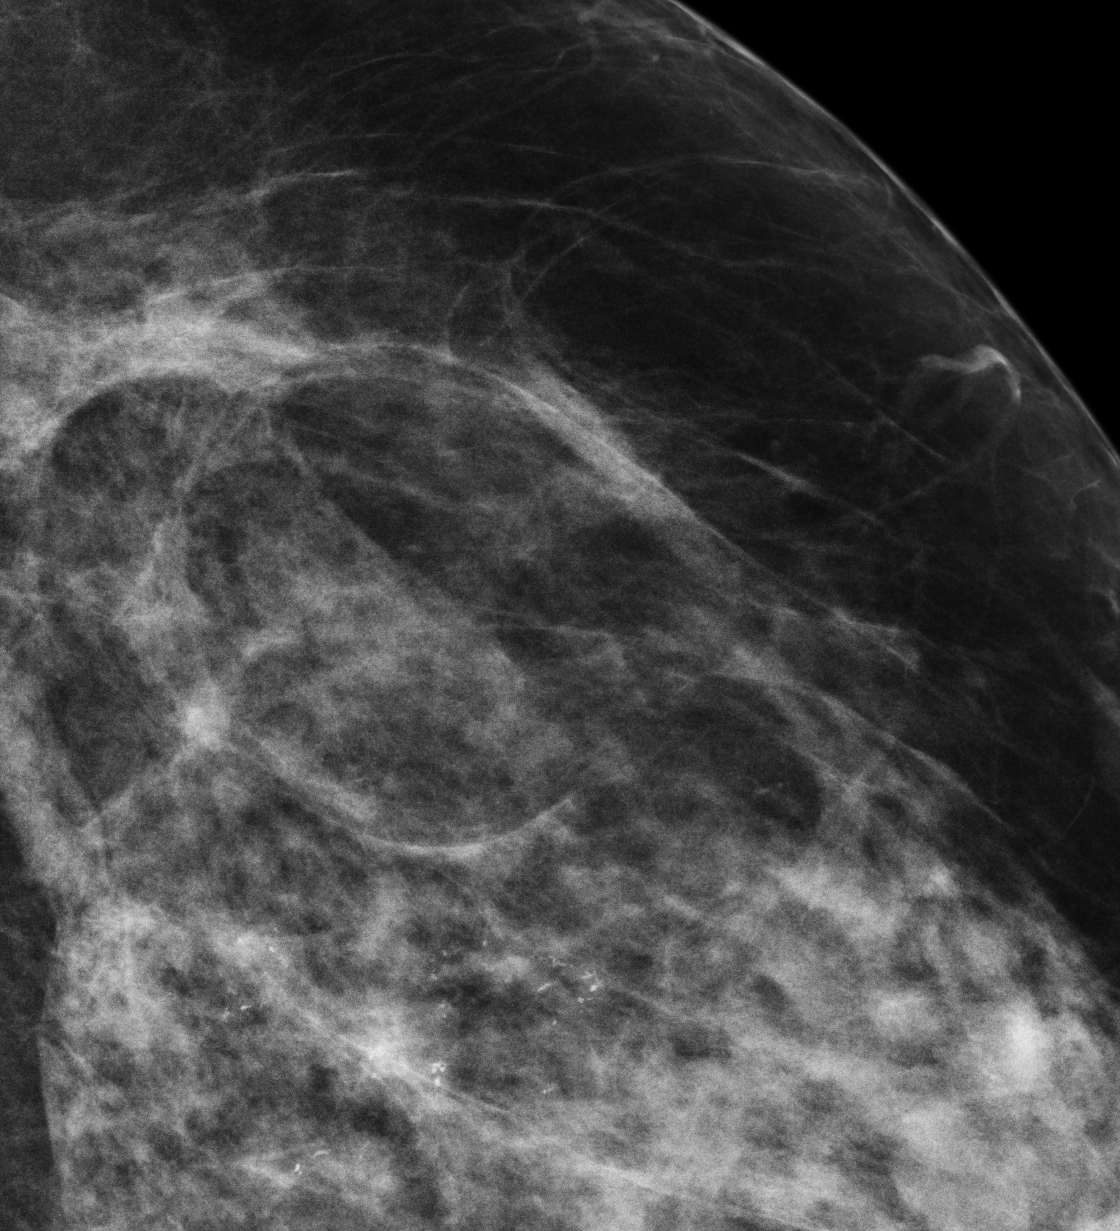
This image is cropped from a mammogram.
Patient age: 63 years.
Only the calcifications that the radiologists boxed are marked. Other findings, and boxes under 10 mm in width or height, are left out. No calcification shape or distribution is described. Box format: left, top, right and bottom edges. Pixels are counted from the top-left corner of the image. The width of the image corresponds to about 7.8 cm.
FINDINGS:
The radiologists marked calcifications: (left=188, top=899, right=626, bottom=1175).
Size of the box: about 31 x 19 mm (width x height).